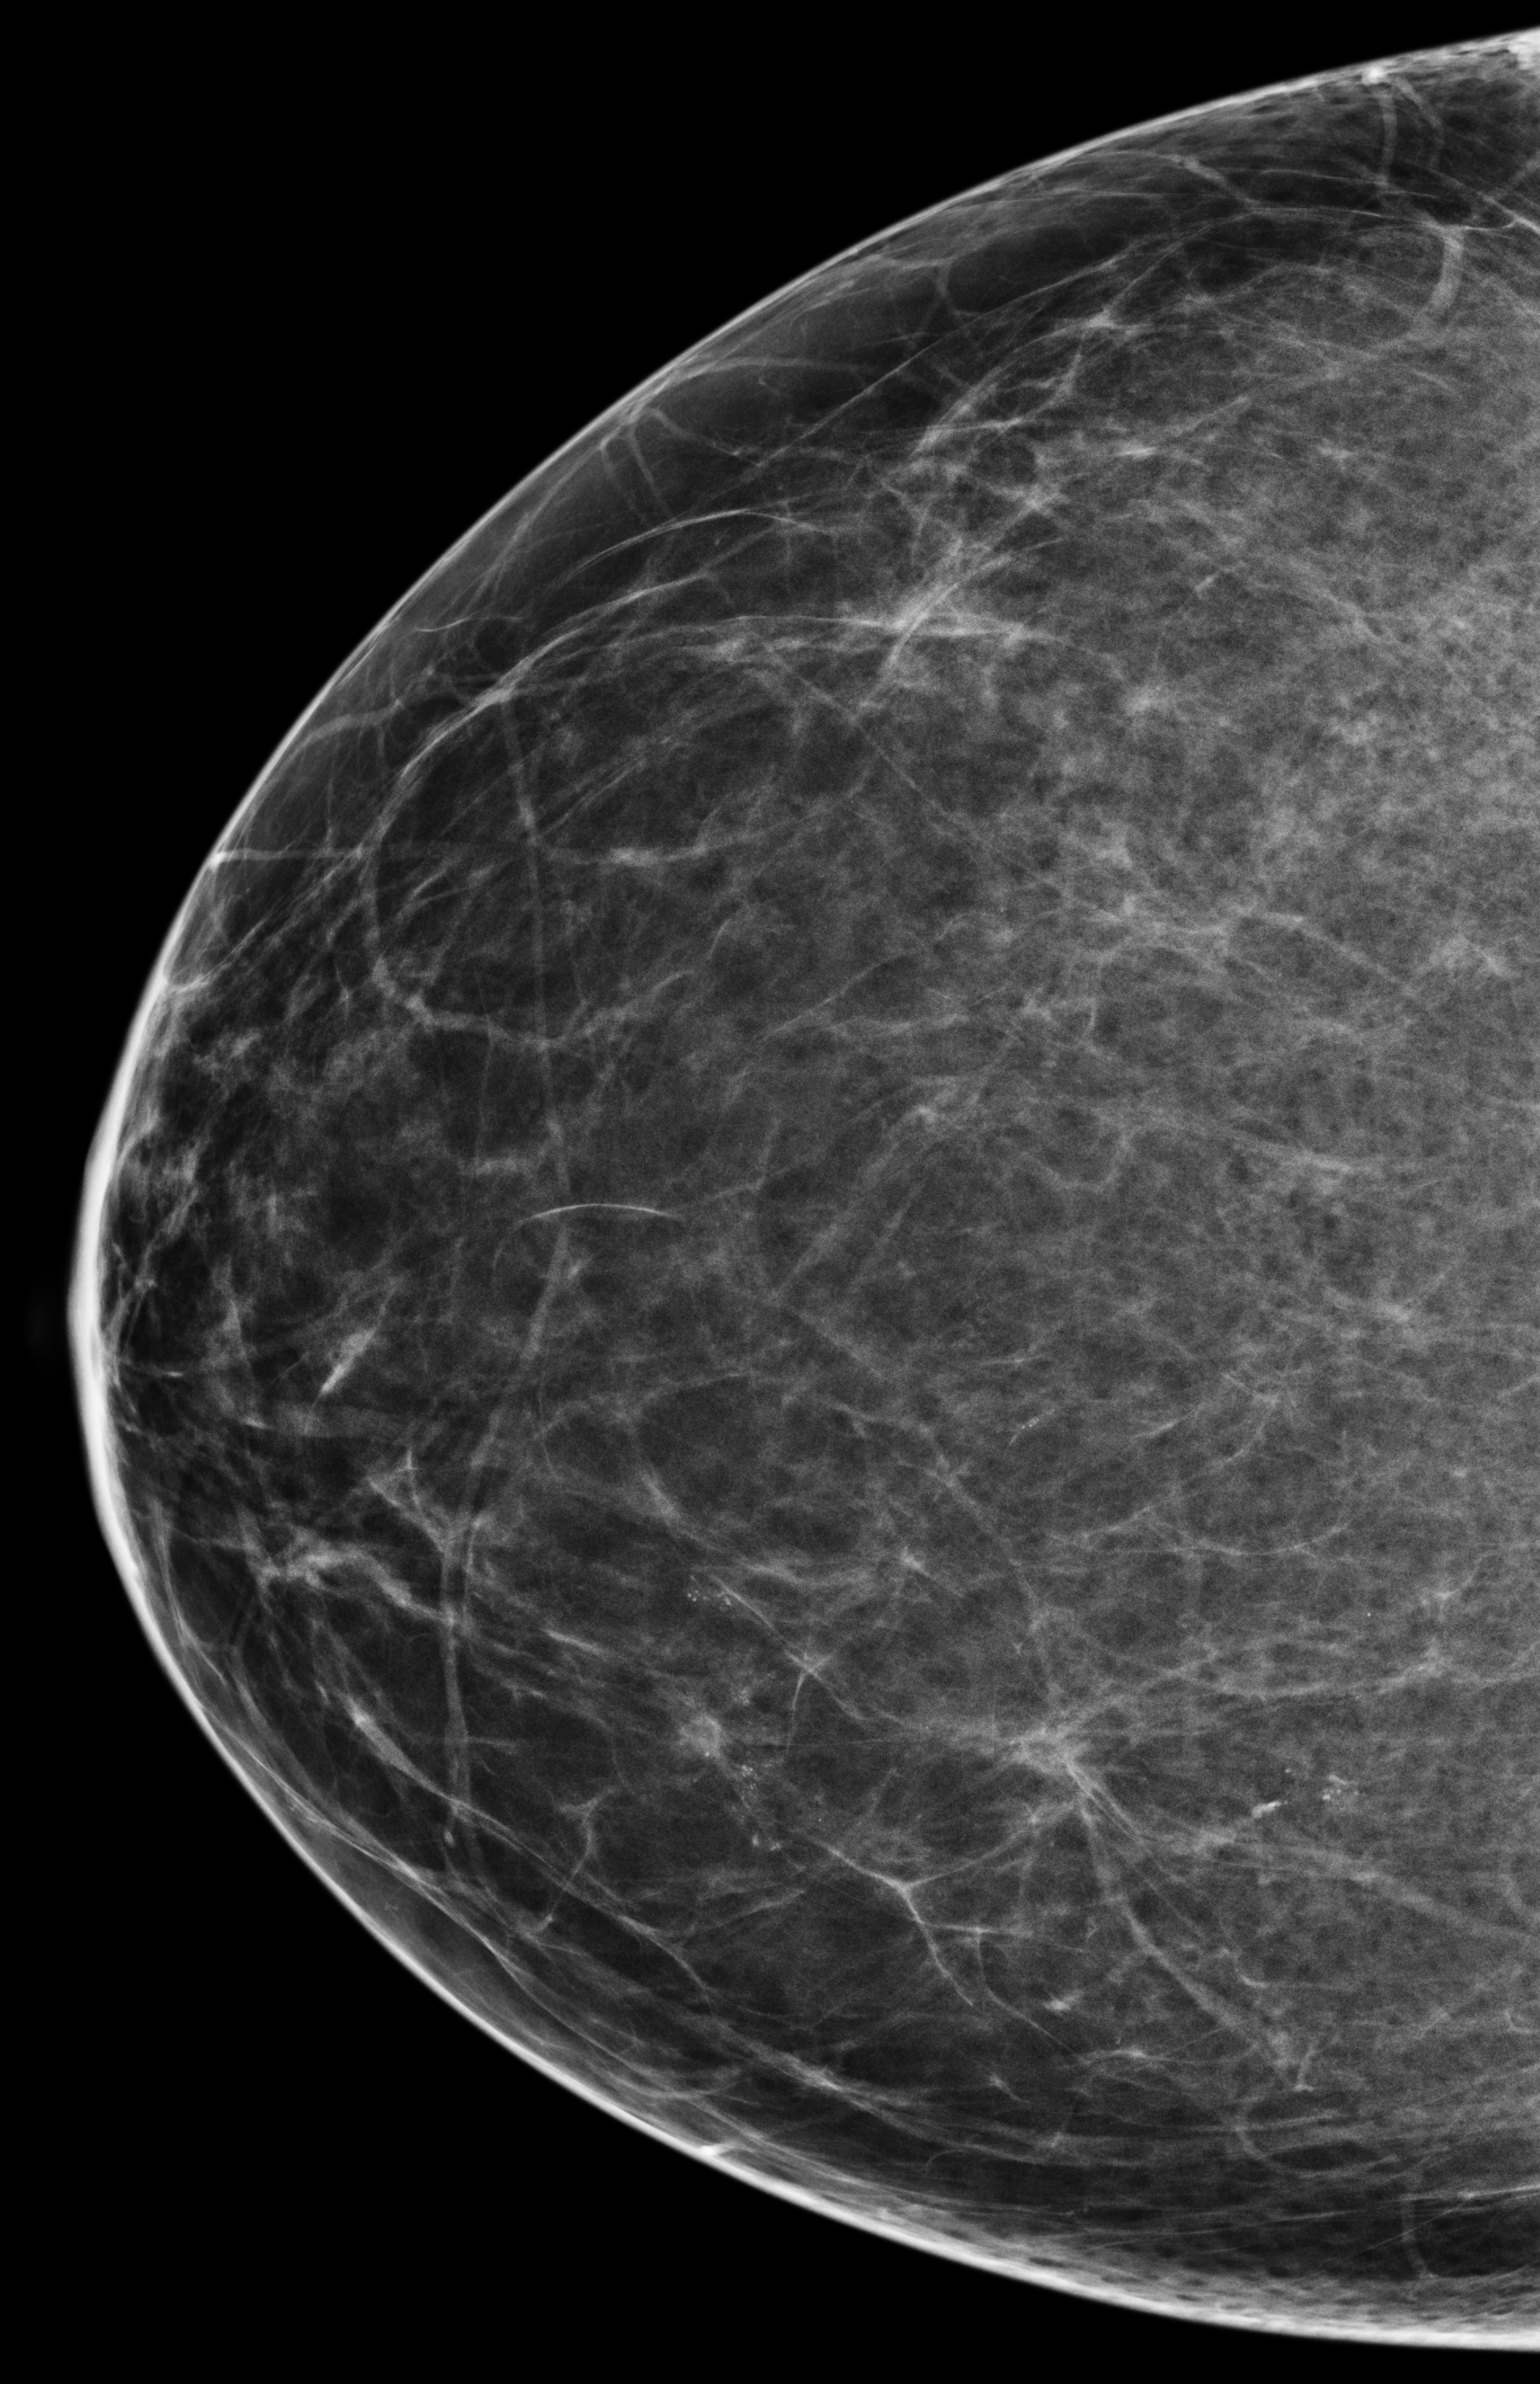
Digital mammography, right breast, craniocaudal projection.
Mammography unit: Hologic.
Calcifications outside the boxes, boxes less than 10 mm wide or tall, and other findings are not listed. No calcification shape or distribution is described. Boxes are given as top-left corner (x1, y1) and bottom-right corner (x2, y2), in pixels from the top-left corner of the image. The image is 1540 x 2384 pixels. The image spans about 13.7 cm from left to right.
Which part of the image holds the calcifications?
In the image, one box marks microcalcifications, at (x1=267, y1=1460, x2=1411, y2=2022).
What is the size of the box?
Size of the box: about 102 x 50 mm (width x height).